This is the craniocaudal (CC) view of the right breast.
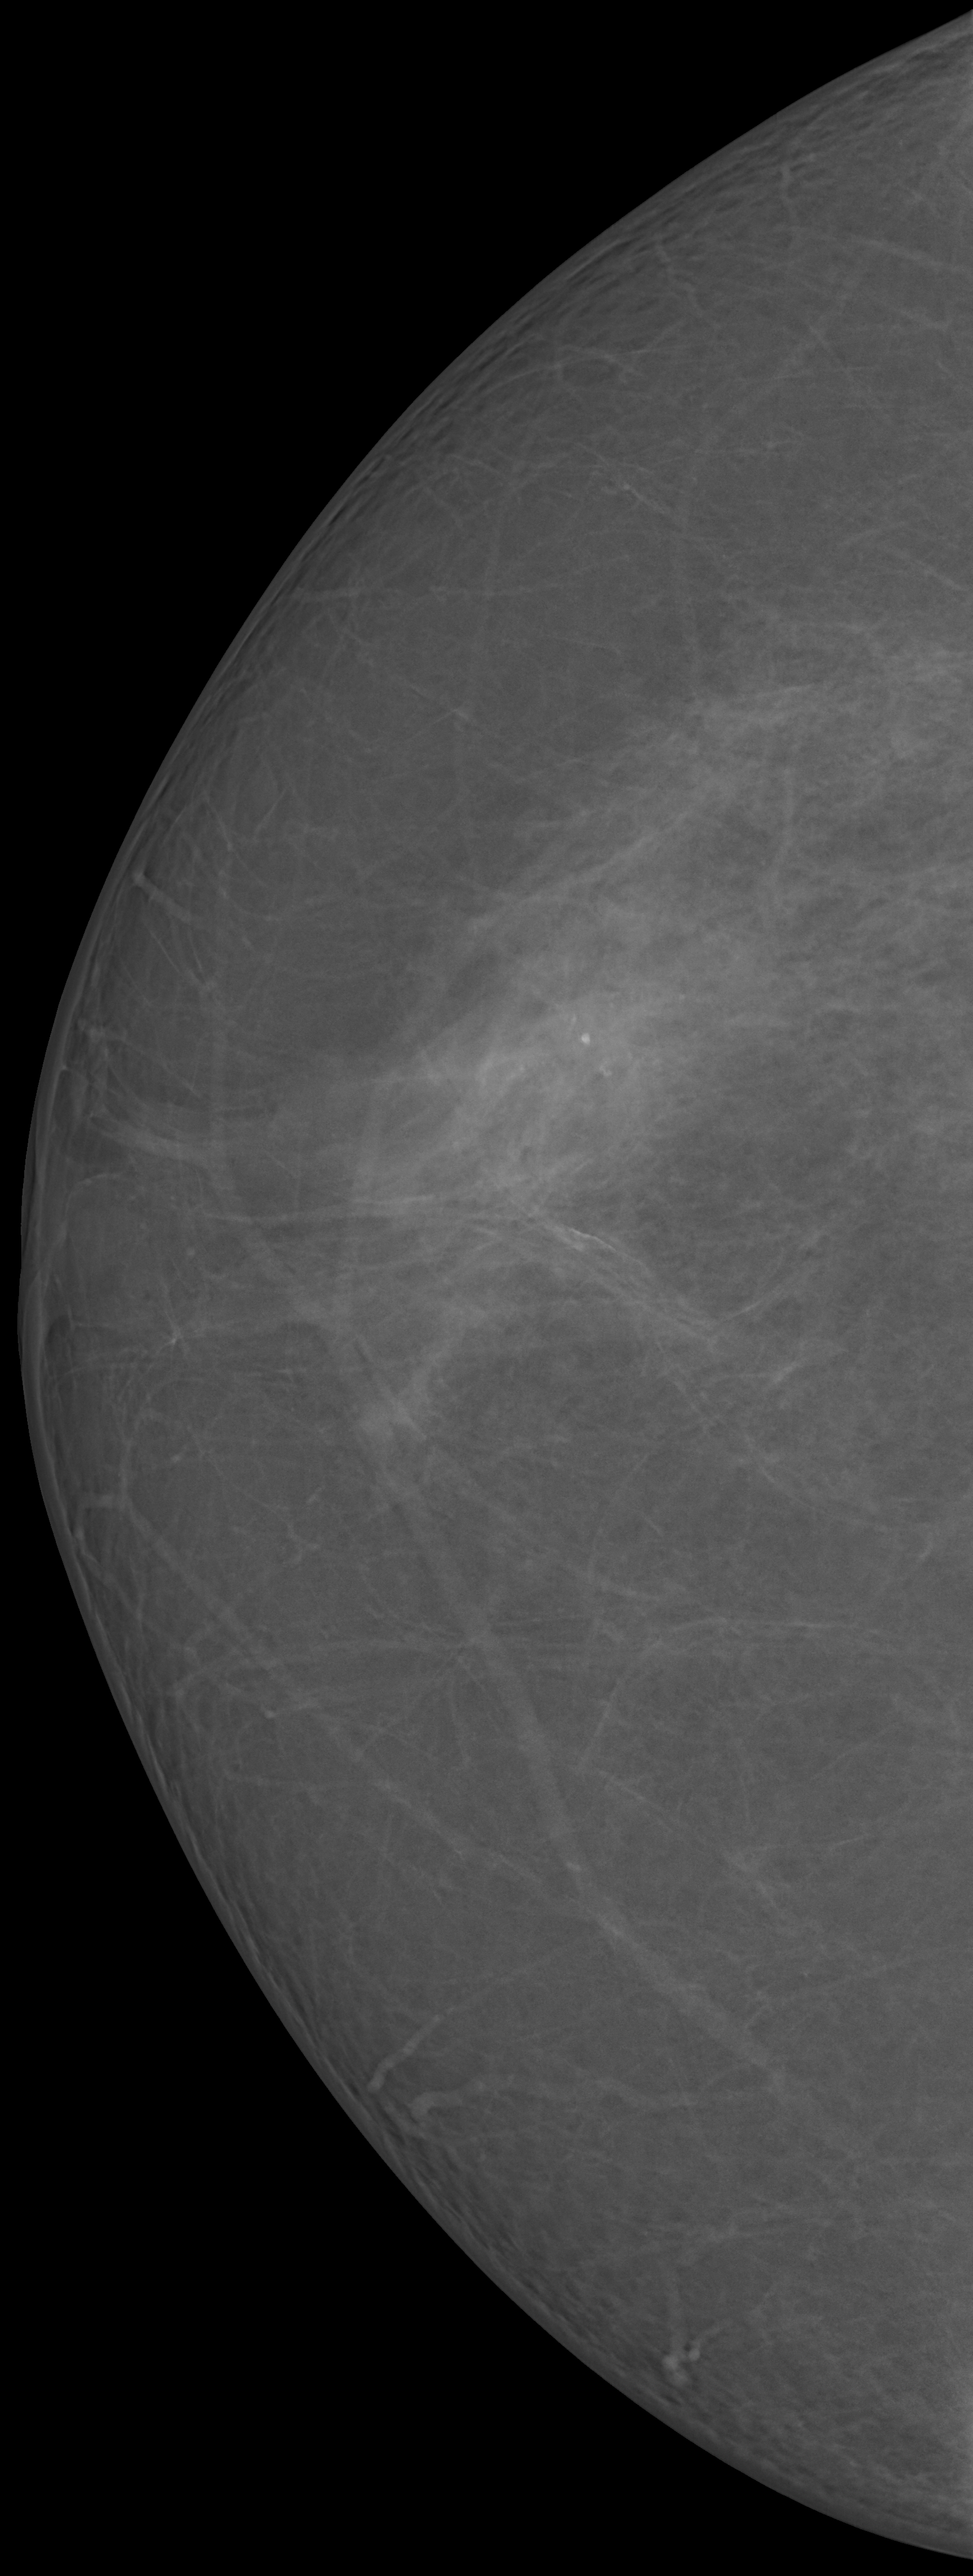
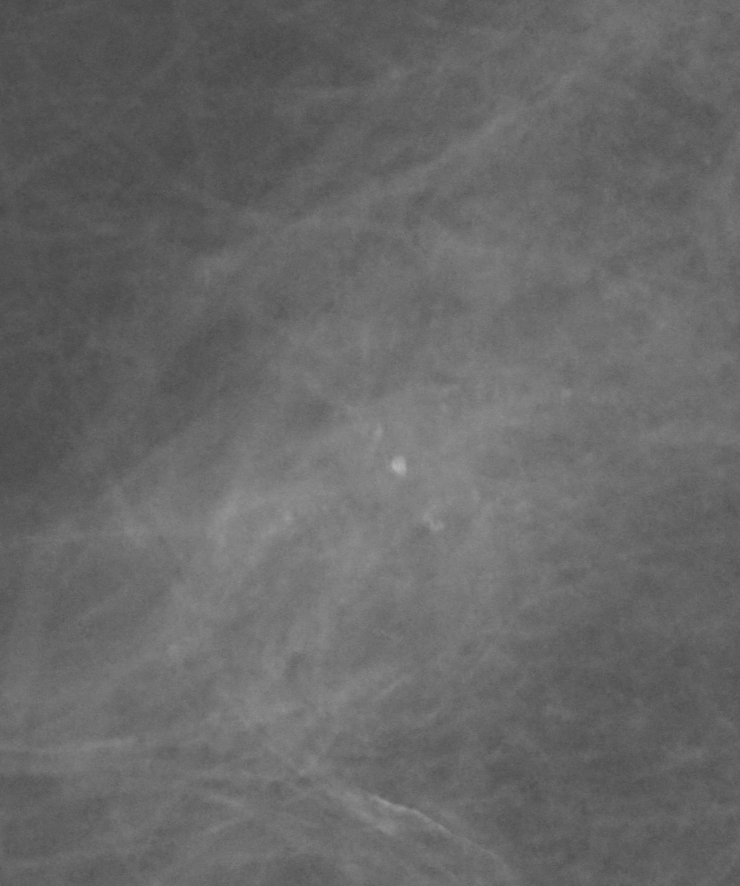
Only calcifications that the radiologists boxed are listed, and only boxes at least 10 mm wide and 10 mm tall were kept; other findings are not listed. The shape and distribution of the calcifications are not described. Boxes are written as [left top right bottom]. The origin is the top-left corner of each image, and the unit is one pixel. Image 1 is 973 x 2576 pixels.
Microcalcifications are marked in image 1 (one box): [539 966 731 1102].
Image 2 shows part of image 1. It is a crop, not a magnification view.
Marked in image 2: microcalcifications, at [318 340 652 575].